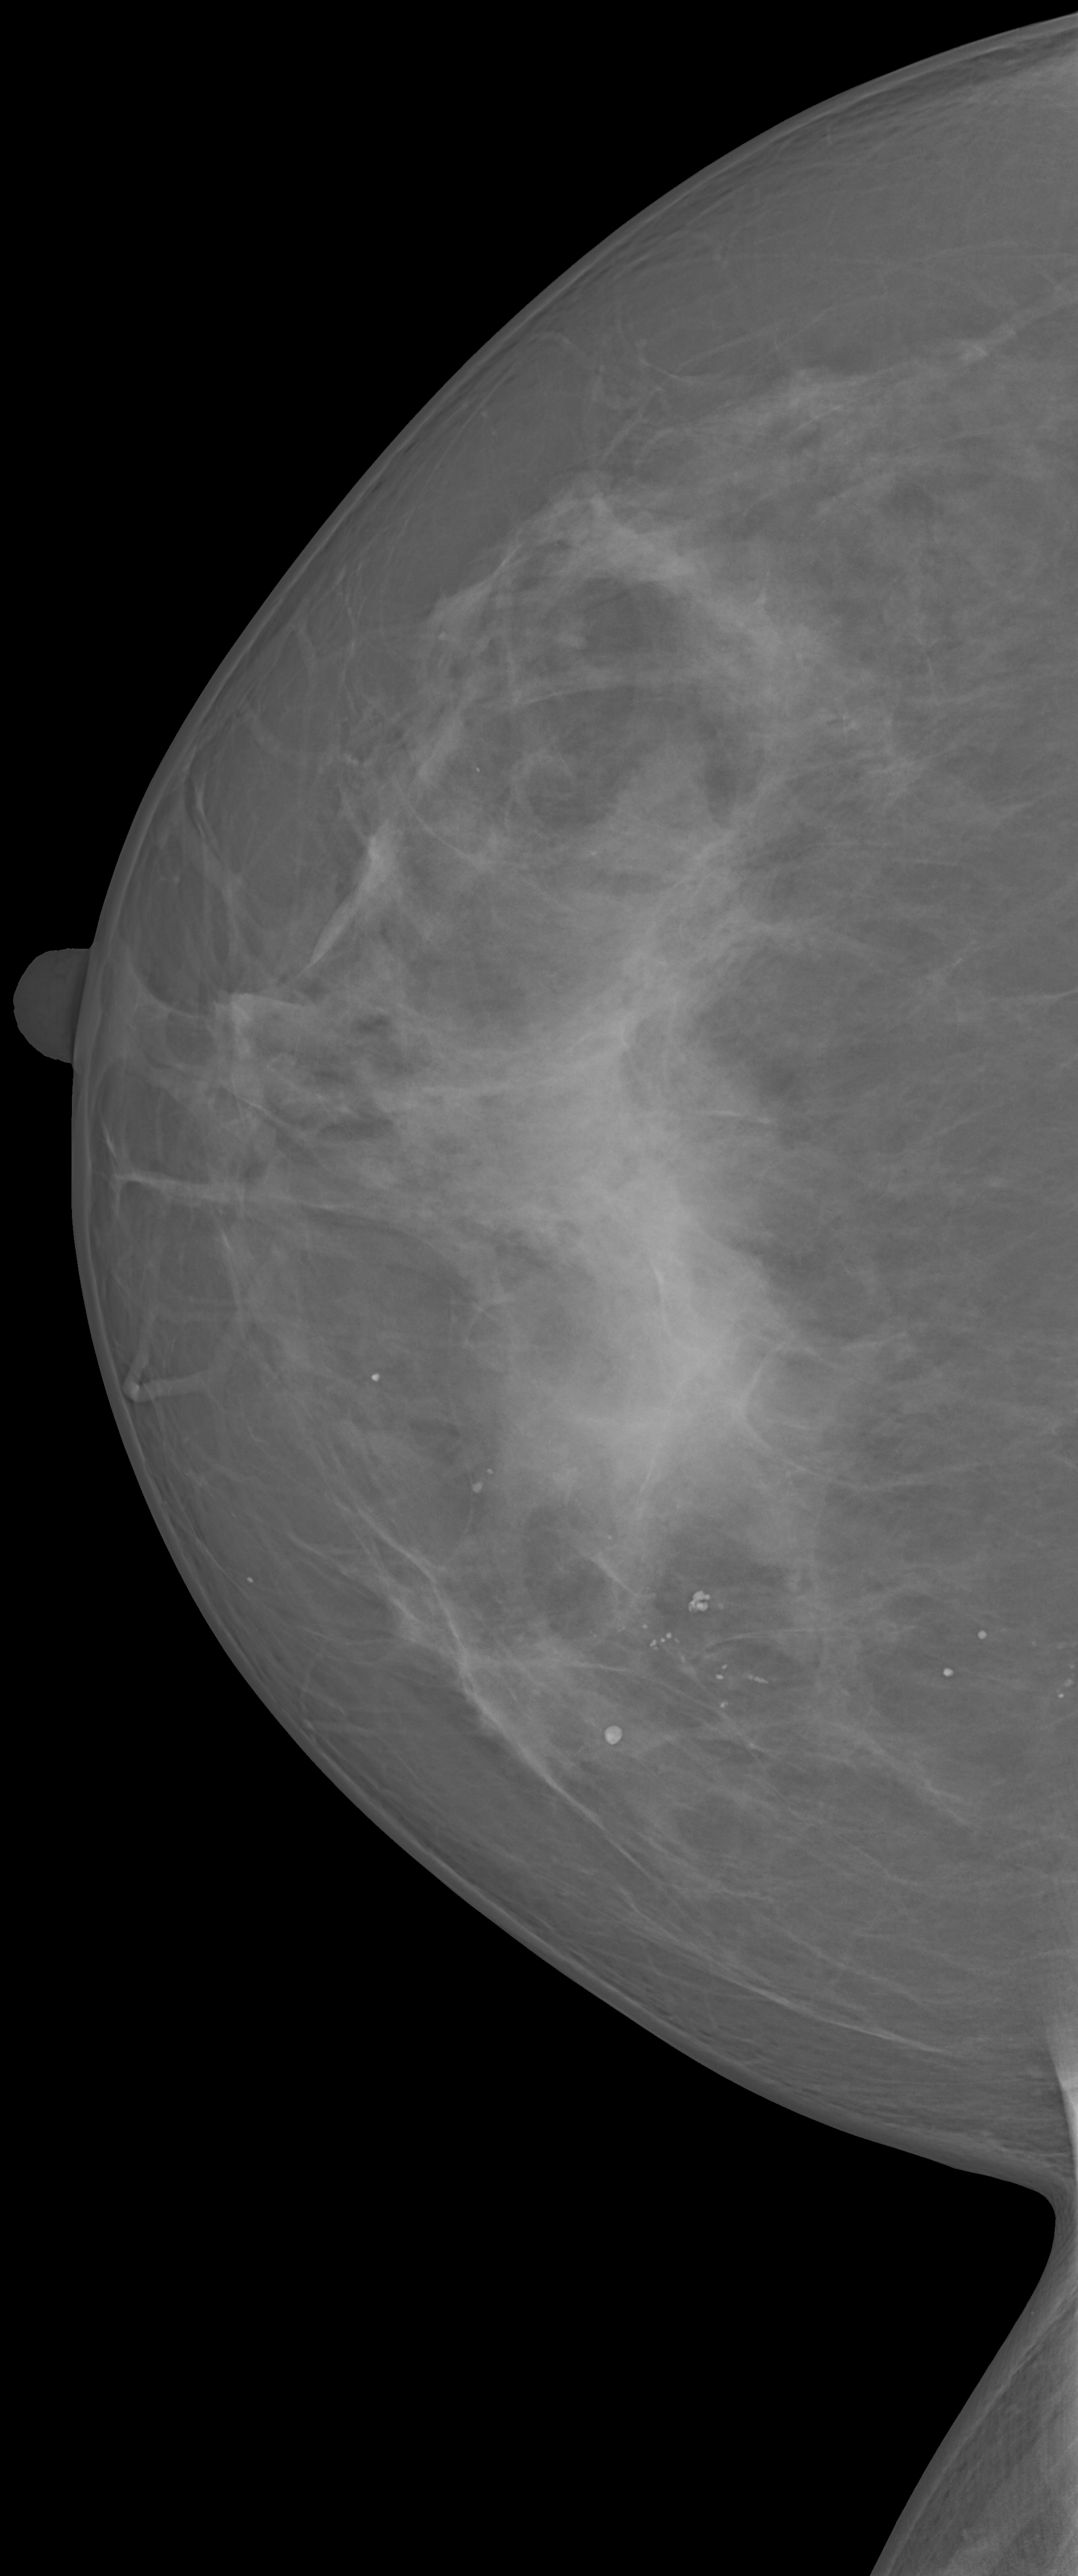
Mammogram of the right breast, craniocaudal view.
Mammography unit: Philips.
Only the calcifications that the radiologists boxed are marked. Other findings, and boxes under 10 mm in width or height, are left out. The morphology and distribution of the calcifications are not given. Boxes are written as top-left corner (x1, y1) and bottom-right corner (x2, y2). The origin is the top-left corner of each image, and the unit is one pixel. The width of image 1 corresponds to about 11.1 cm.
{"image": 1, "finding": "calcifications", "boxes": [{"x1": 585, "y1": 1463, "x2": 1078, "y2": 1723}], "box_sizes": ["51 x 27 mm"]}
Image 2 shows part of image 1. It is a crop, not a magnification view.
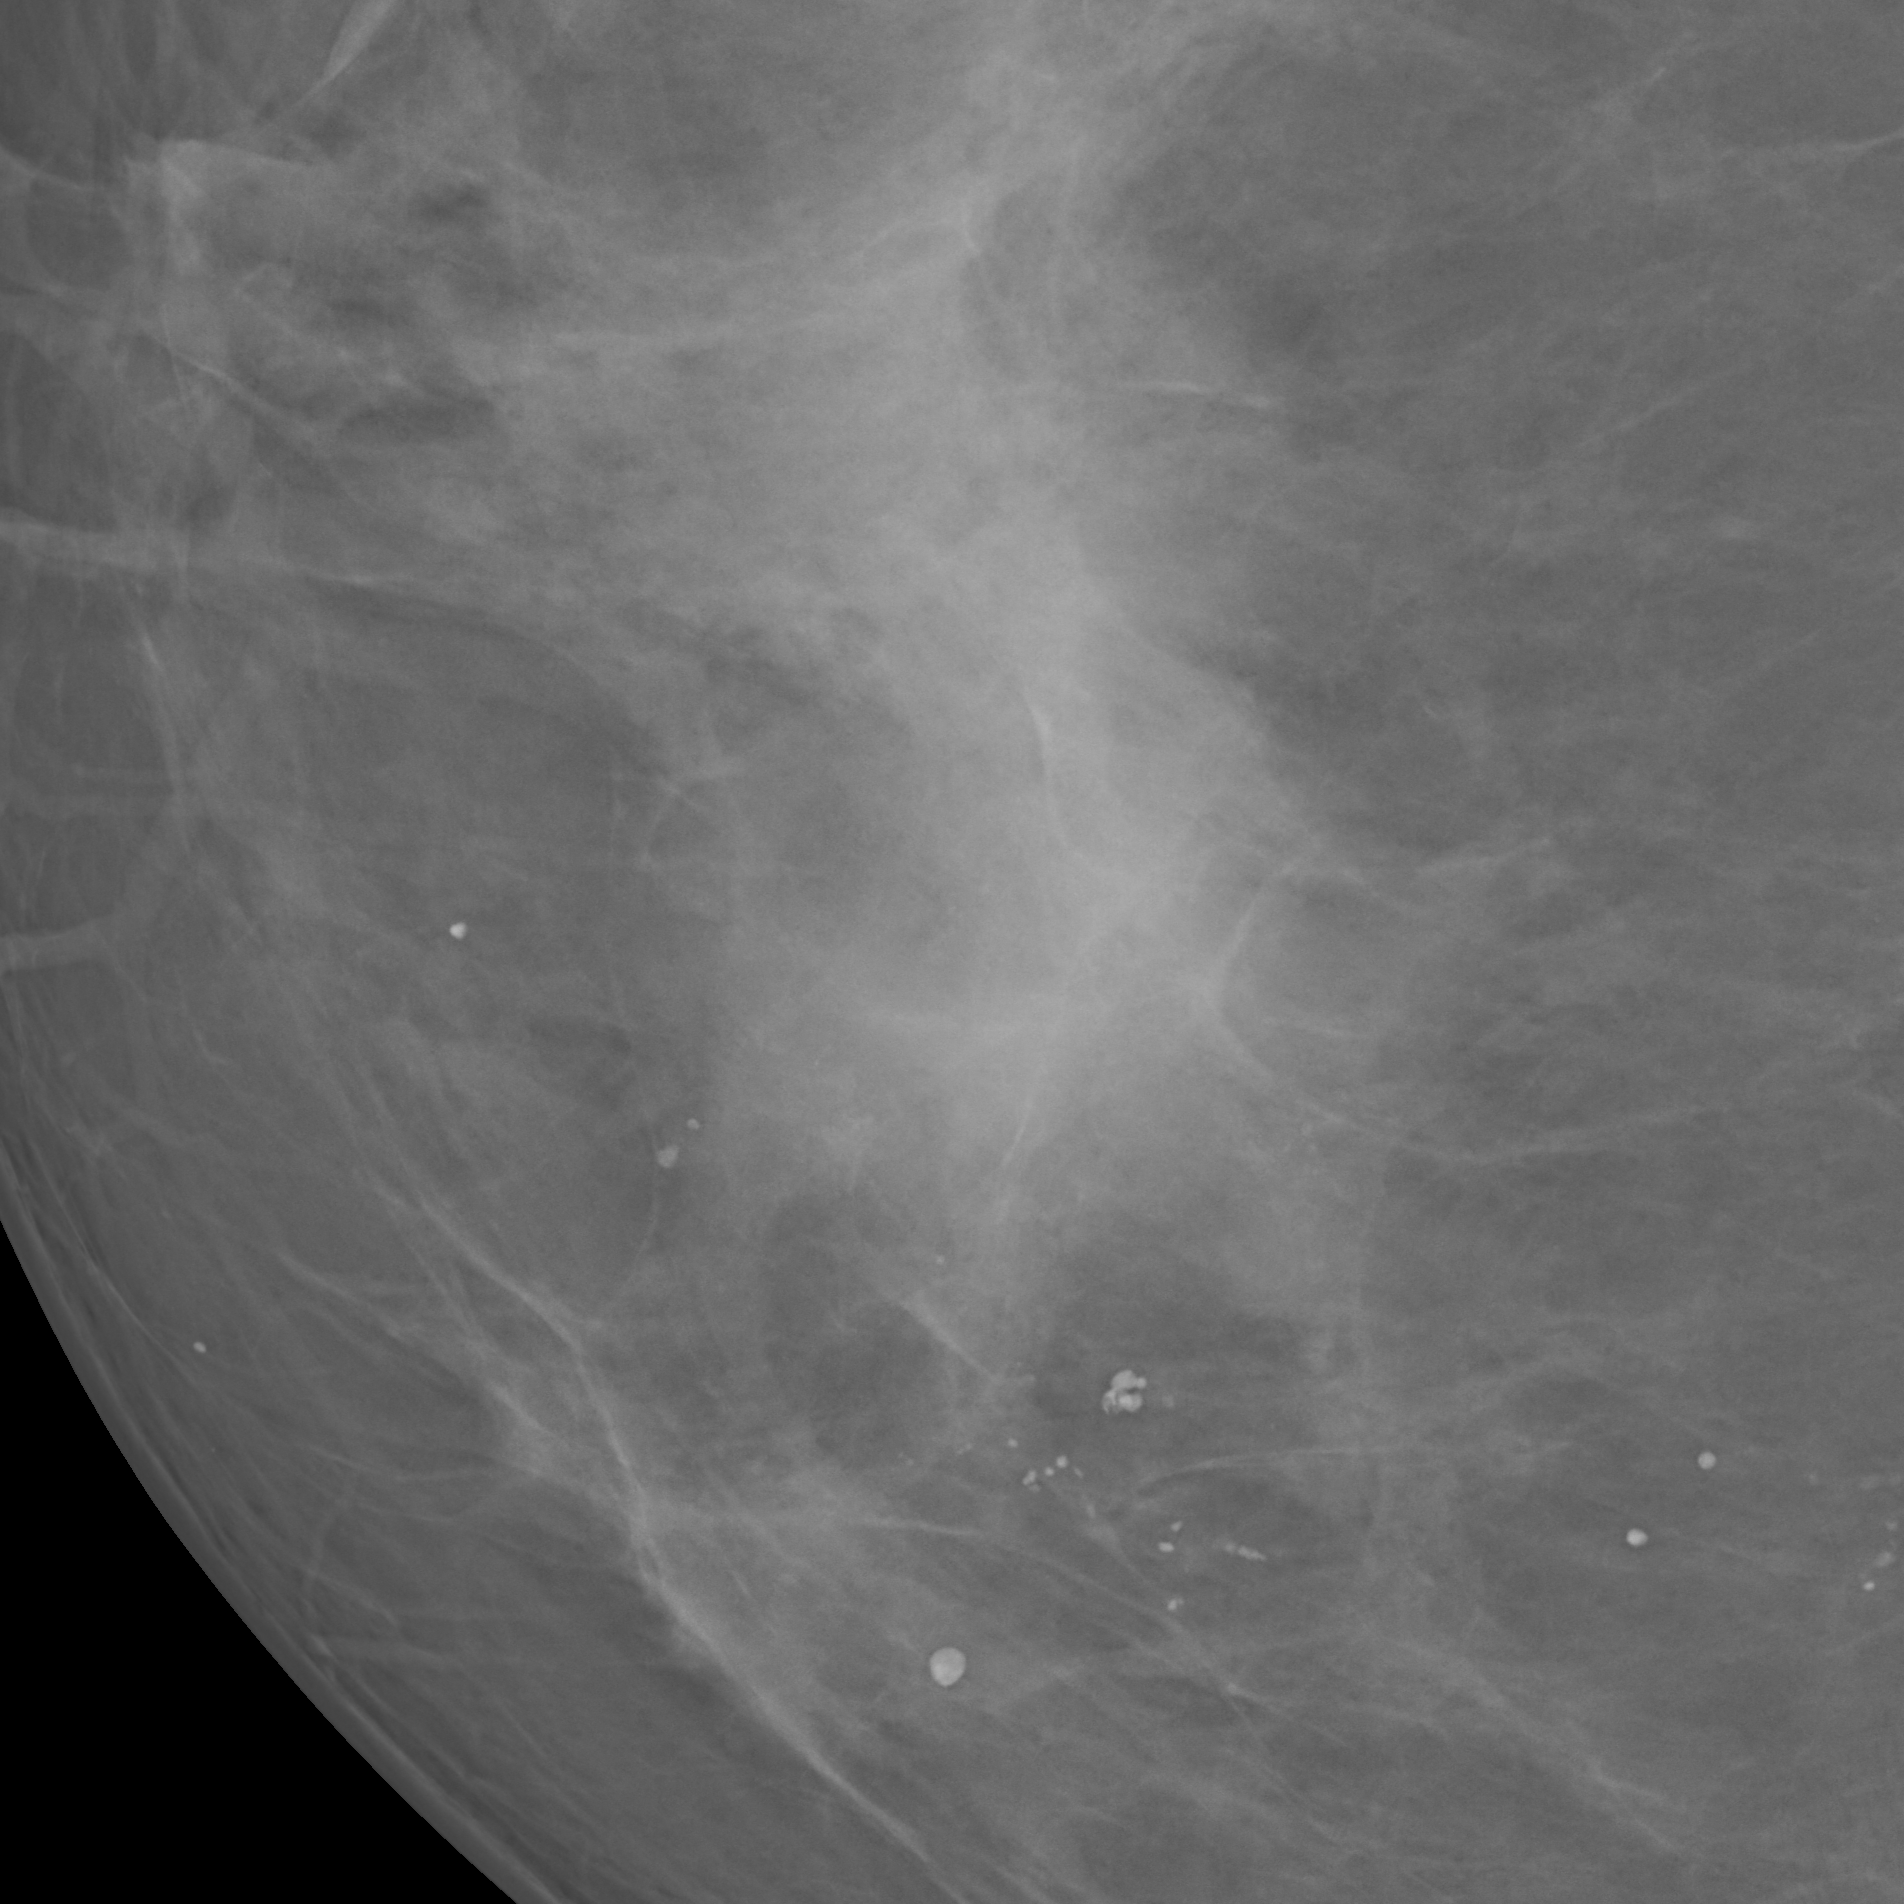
{"image": 2, "finding": "calcifications", "boxes": [{"x1": 889, "y1": 1106, "x2": 1904, "y2": 1641}]}